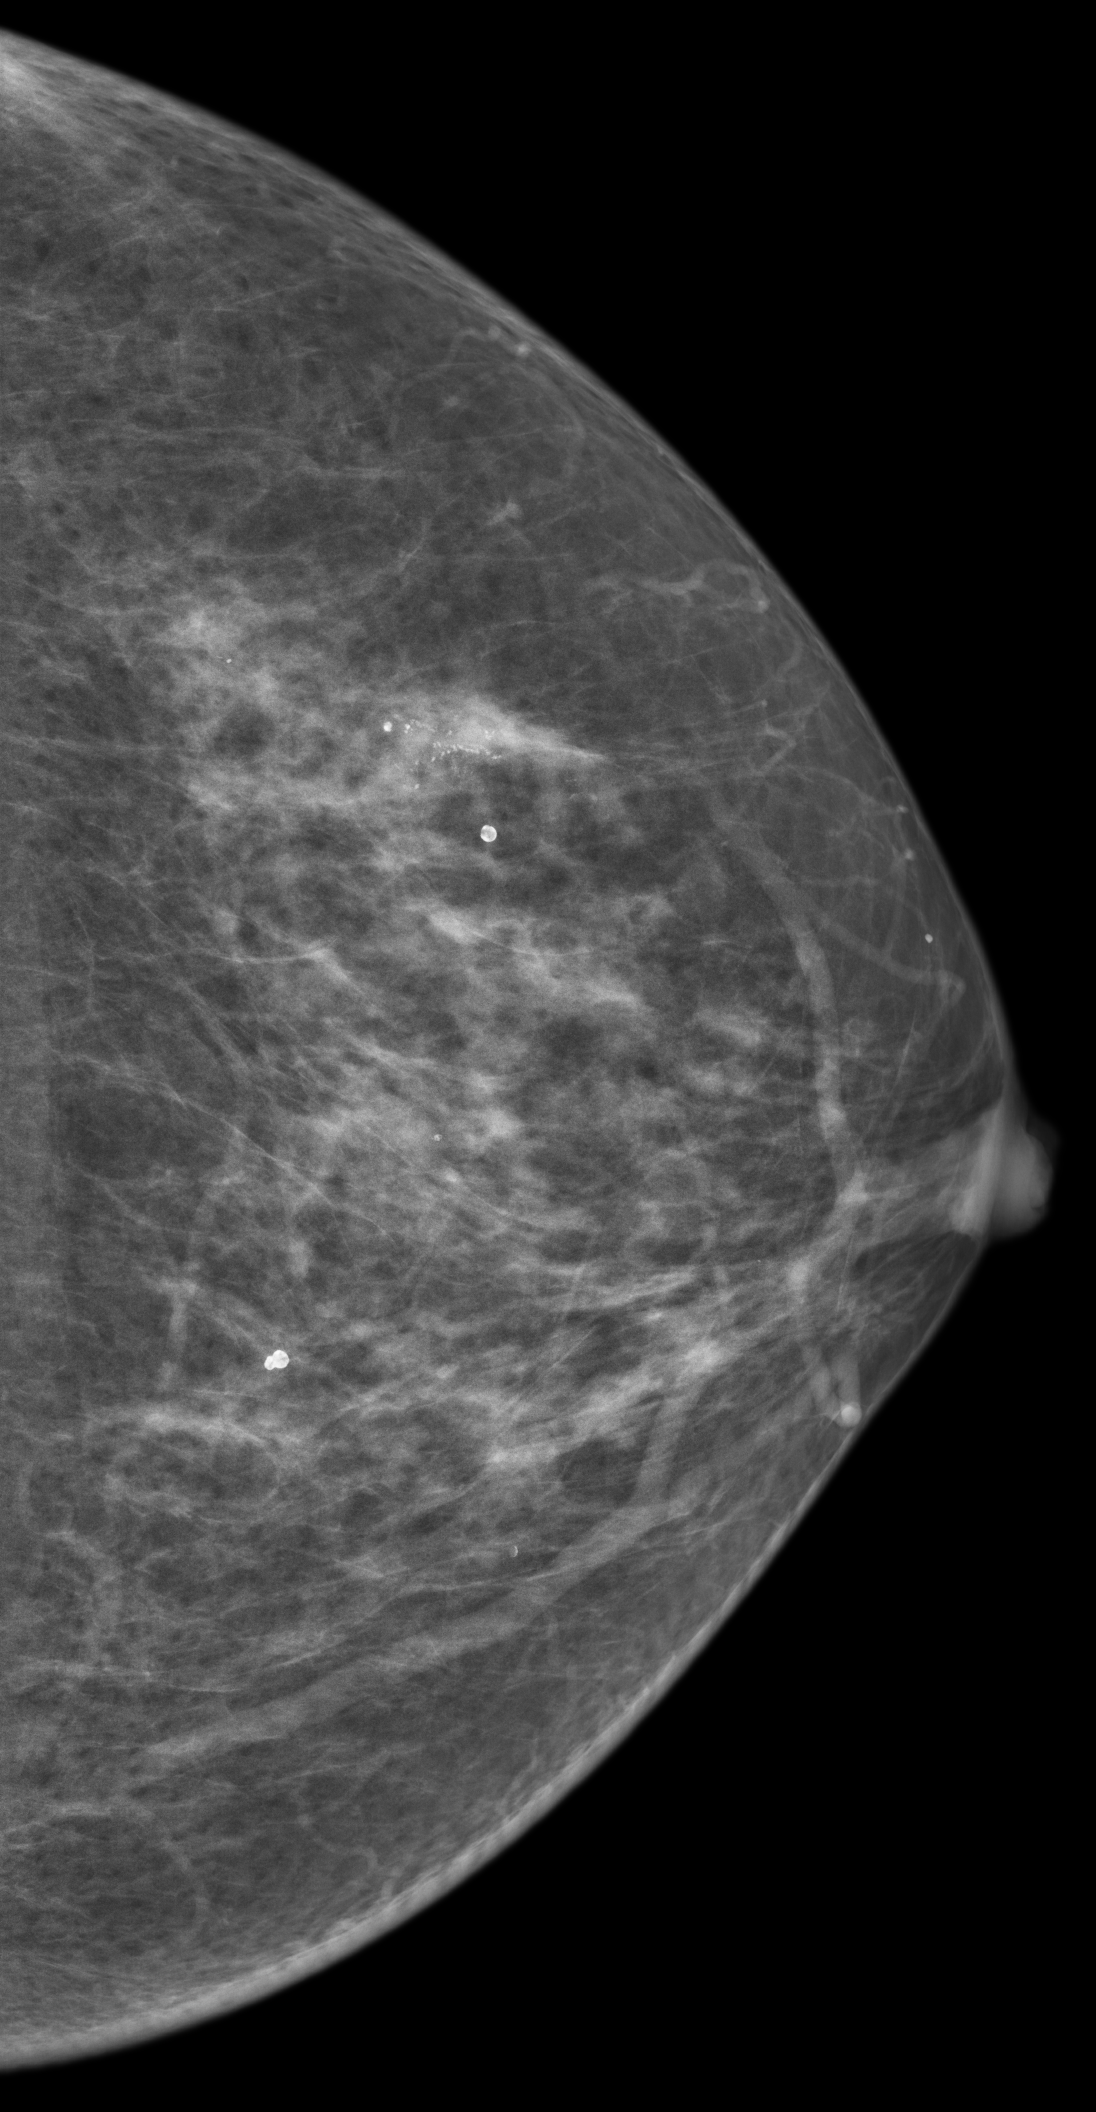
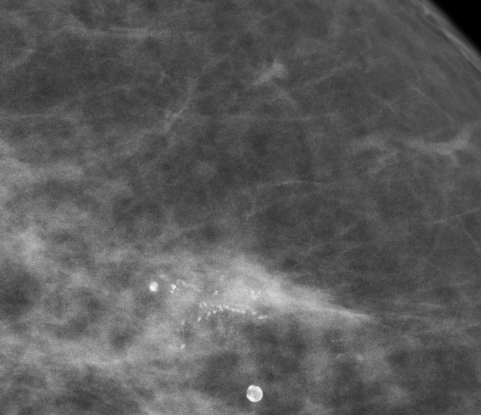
Digital mammography, left breast, craniocaudal (CC) projection.
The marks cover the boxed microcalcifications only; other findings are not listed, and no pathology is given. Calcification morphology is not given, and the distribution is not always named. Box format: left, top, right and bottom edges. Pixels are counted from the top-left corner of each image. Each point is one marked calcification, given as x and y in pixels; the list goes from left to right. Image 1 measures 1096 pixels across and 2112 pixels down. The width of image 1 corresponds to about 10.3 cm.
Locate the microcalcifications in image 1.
The radiologists marked microcalcifications in image 1: (left=362, top=697, right=610, bottom=813).
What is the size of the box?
Size of the box: about 23 x 11 mm (width x height).
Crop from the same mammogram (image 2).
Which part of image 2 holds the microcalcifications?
The marked calcifications lie within (left=128, top=257, right=376, bottom=373) in image 2.
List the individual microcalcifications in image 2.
Individual microcalcifications marked in image 2 (19): (x=152, y=287), (x=174, y=286), (x=182, y=322), (x=182, y=346), (x=184, y=283), (x=194, y=287), (x=199, y=318), (x=205, y=304), (x=209, y=313), (x=214, y=311), (x=216, y=292), (x=219, y=306), (x=226, y=306), (x=233, y=309), (x=237, y=310), (x=252, y=292), (x=253, y=312), (x=261, y=317), (x=339, y=355).